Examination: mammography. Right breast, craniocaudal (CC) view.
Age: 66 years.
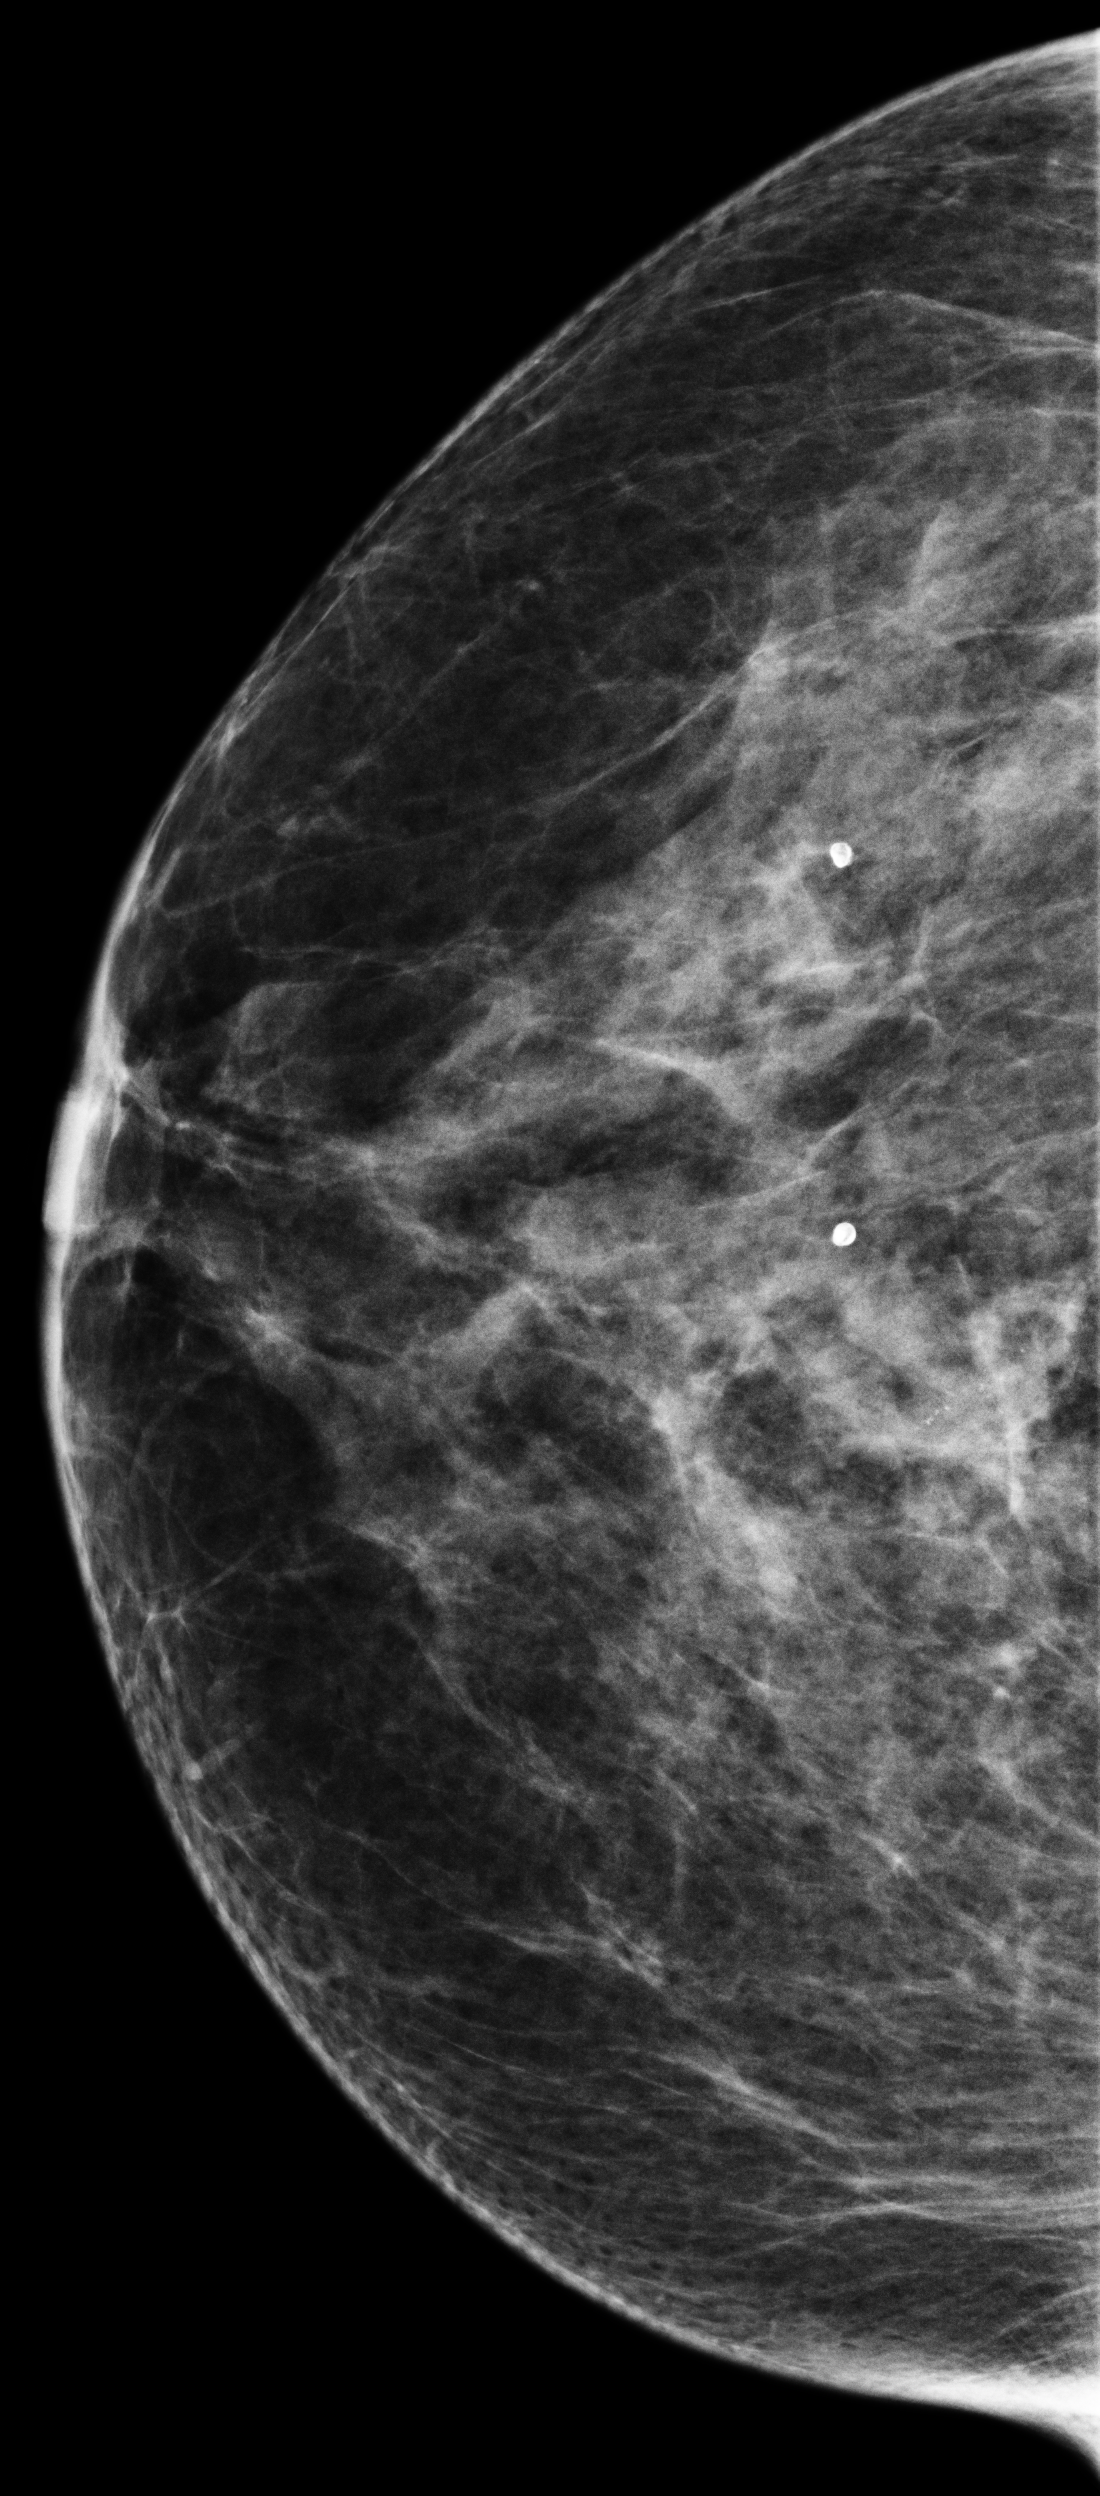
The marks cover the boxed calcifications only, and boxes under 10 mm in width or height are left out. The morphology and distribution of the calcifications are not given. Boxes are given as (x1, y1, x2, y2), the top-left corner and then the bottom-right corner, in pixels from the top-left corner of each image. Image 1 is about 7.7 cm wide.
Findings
Microcalcifications are marked in image 1 (one box): (867, 1270, 1100, 1456).
Size of the box: about 16 x 13 mm (width x height).
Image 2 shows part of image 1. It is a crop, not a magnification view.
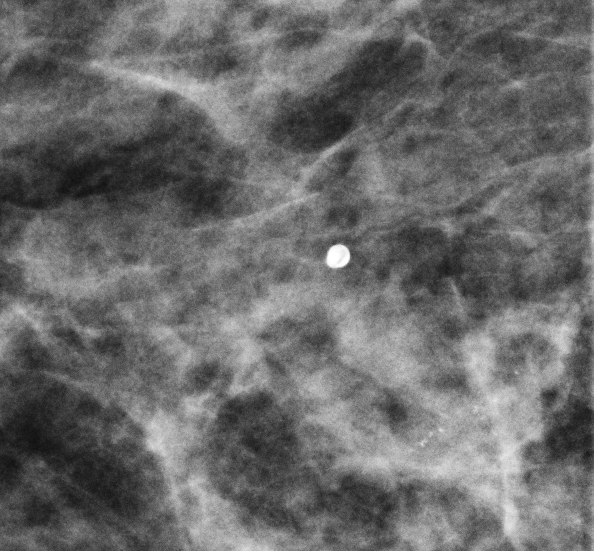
Marked in image 2: microcalcifications, at (361, 292, 594, 478).